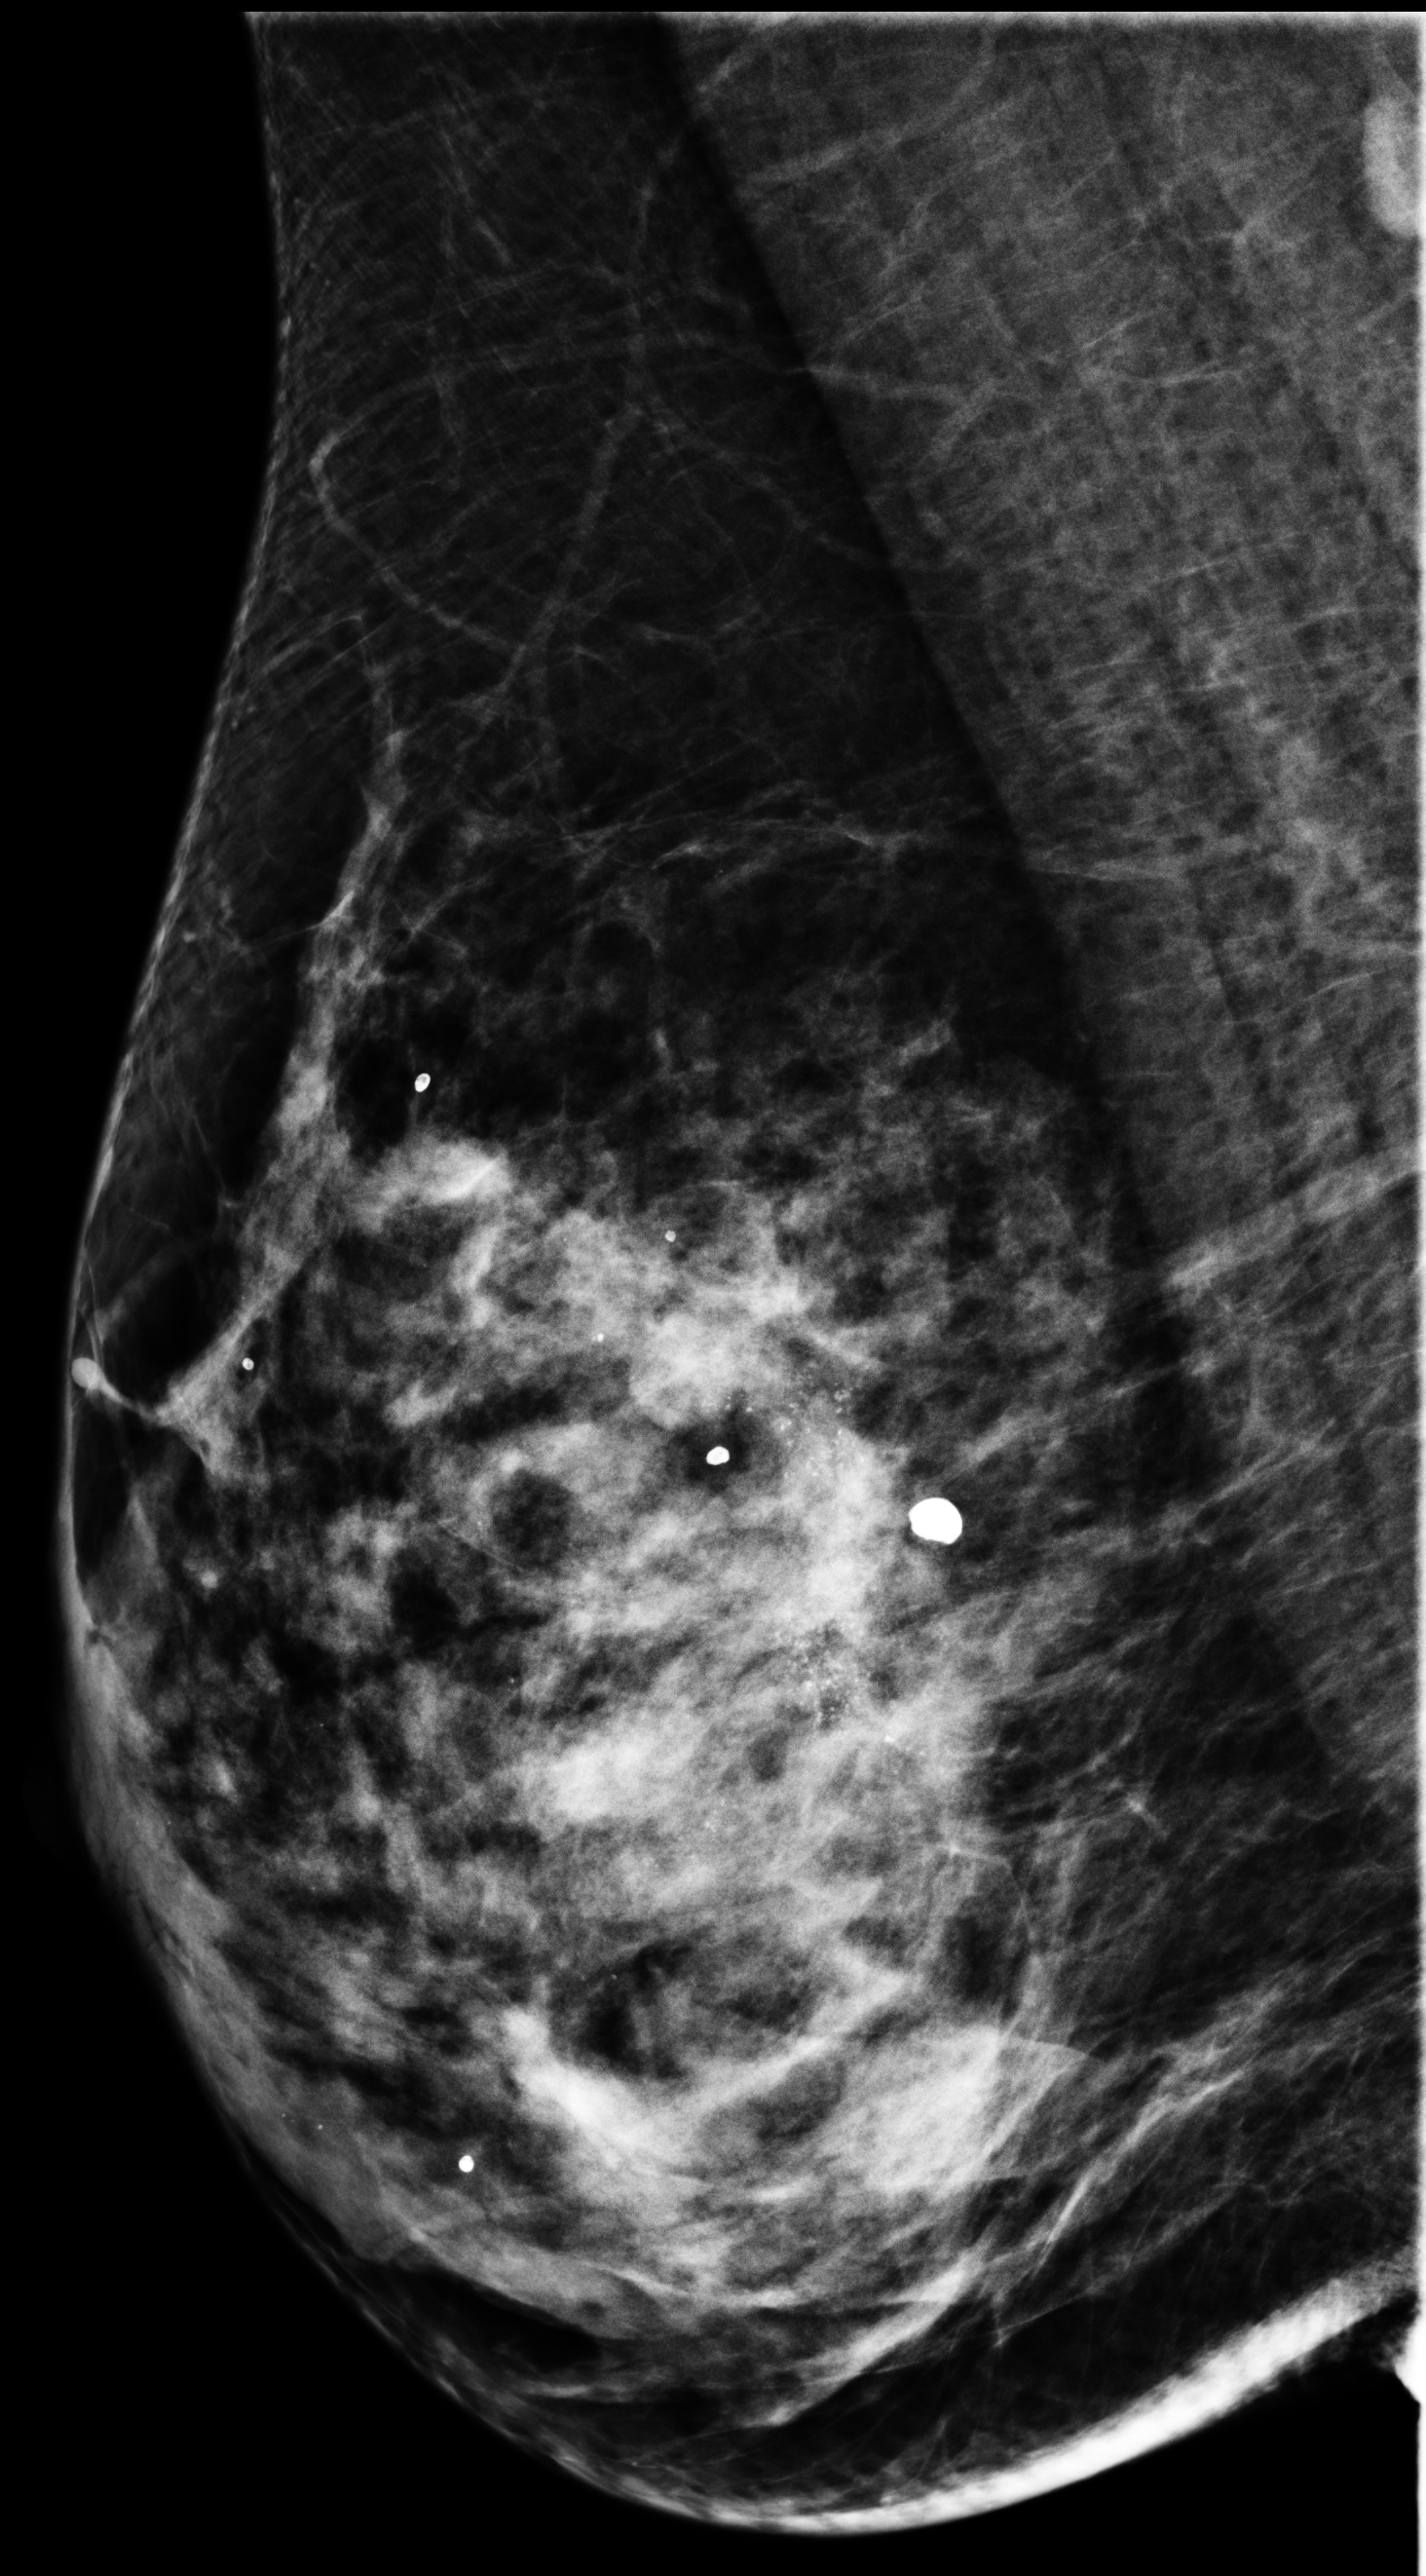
Examination: mammography. Right breast, mediolateral oblique view.
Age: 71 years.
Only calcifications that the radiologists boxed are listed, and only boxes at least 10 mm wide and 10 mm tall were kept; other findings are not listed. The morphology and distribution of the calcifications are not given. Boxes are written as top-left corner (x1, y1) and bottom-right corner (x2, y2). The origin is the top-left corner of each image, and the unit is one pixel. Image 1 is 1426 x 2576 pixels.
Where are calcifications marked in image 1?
In image 1, two boxes mark calcifications, at (x1=725, y1=1345, x2=894, y2=1501) and (x1=734, y1=1585, x2=931, y2=1762).
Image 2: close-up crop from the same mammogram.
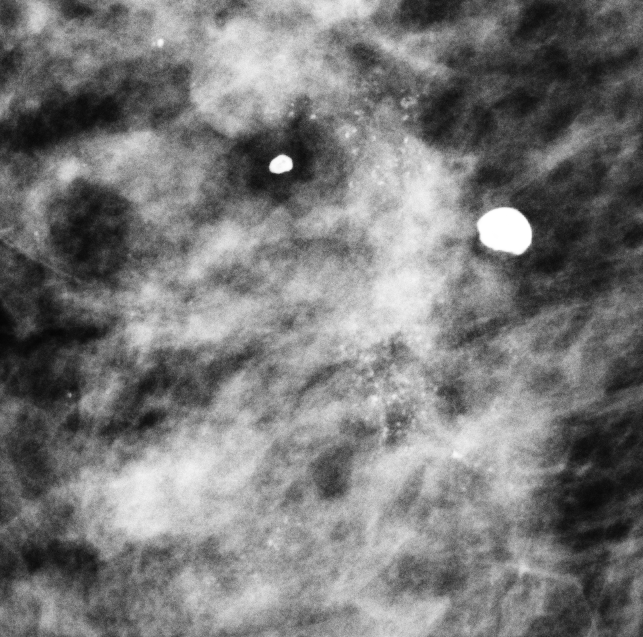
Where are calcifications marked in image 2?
Calcifications are marked in image 2 (two boxes): (x1=288, y1=51, x2=462, y2=211) and (x1=298, y1=297, x2=500, y2=479).